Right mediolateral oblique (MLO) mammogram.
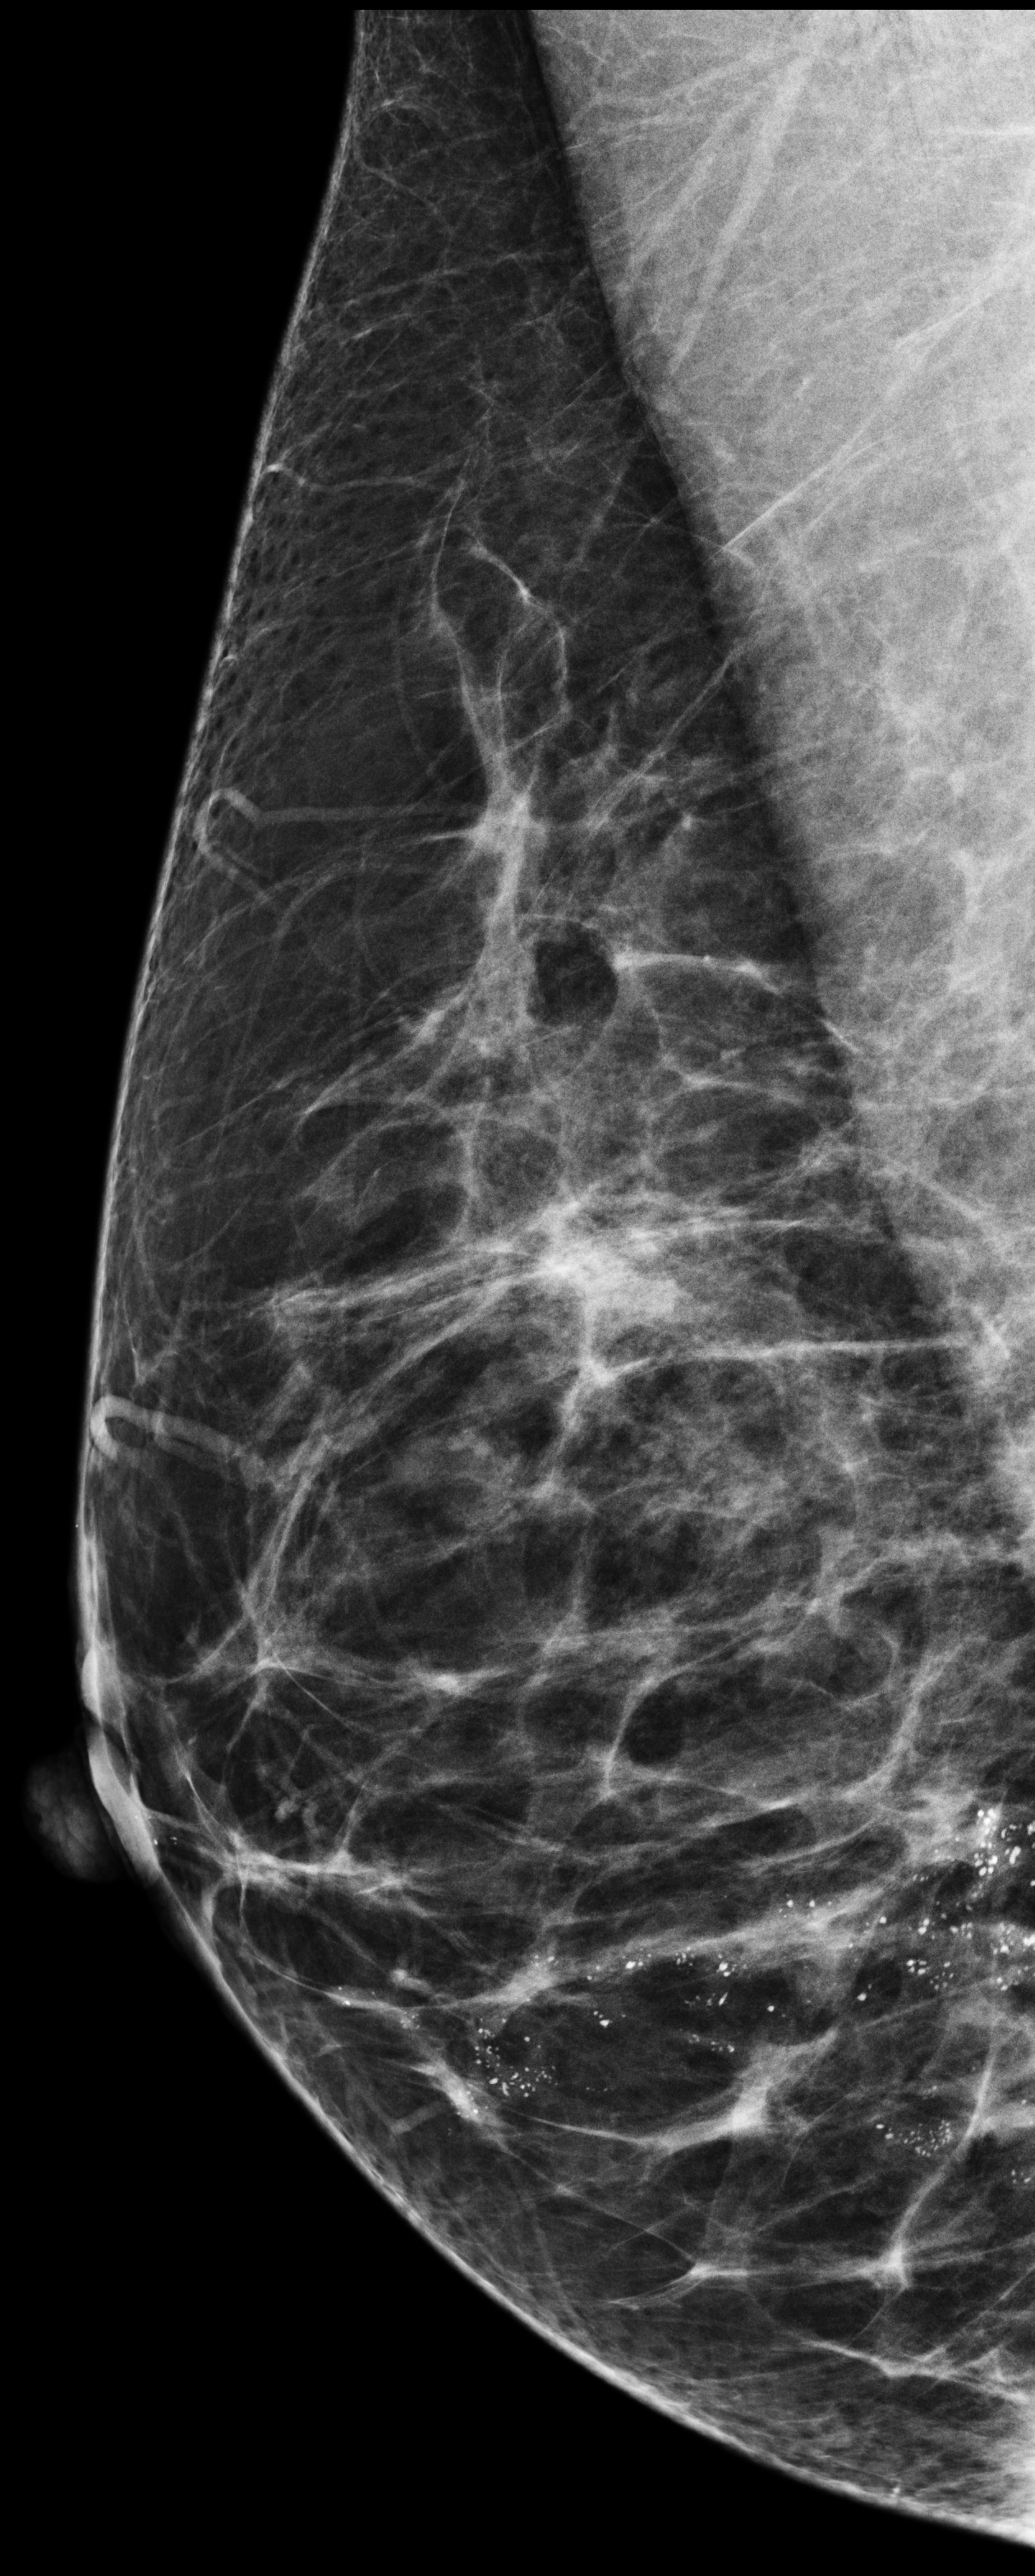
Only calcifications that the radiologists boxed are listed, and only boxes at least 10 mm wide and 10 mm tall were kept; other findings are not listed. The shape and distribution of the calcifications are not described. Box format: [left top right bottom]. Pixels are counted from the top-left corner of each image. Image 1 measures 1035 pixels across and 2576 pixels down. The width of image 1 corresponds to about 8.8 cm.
Calcifications are marked in image 1 (one box): [419 1805 1035 2122].
The box measures about 53 x 27 mm (width x height).
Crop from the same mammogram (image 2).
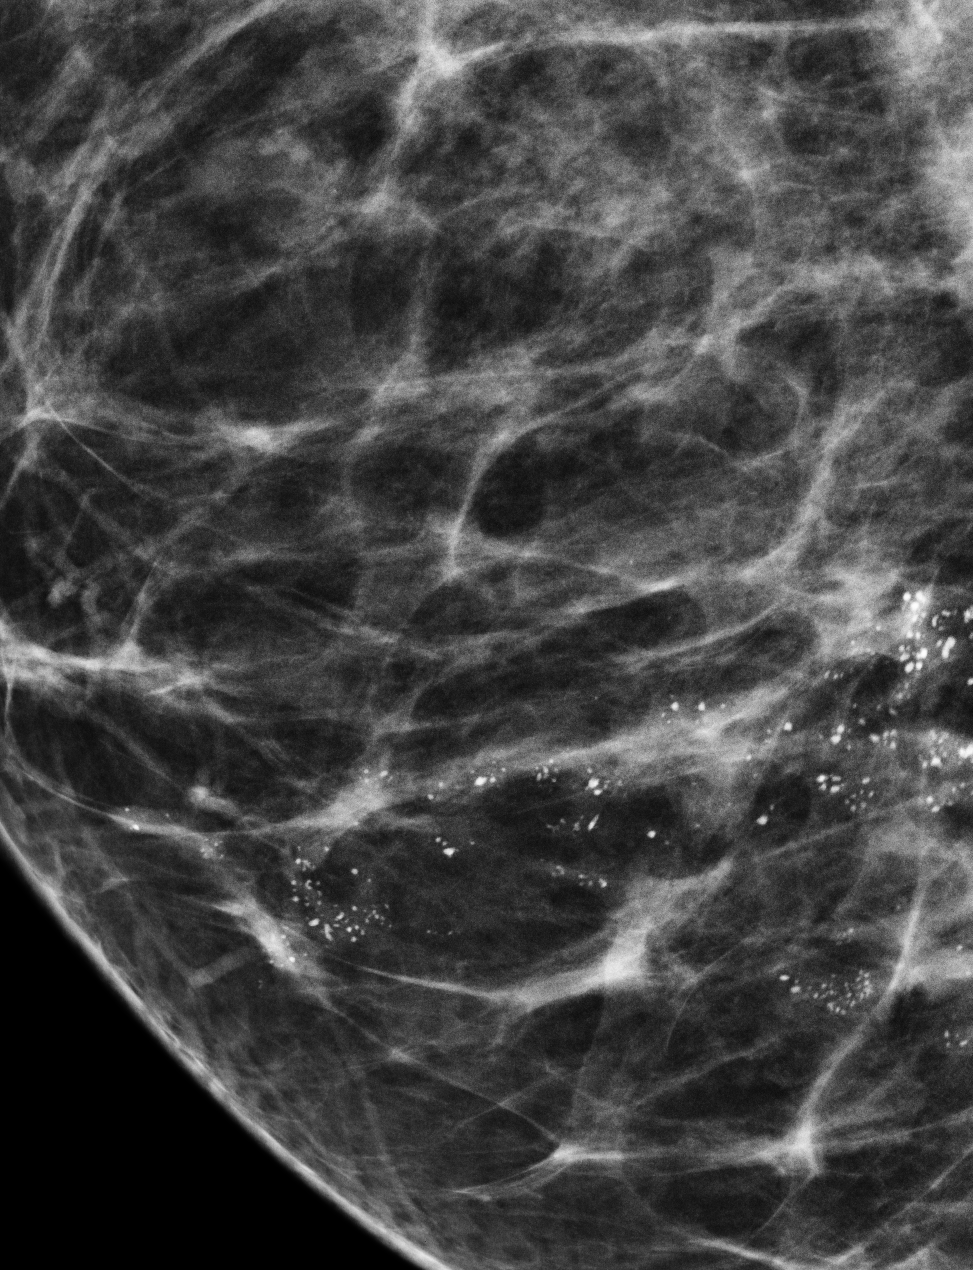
Within this crop (image 2) the box around the marked calcifications lies at [223 587 973 972].